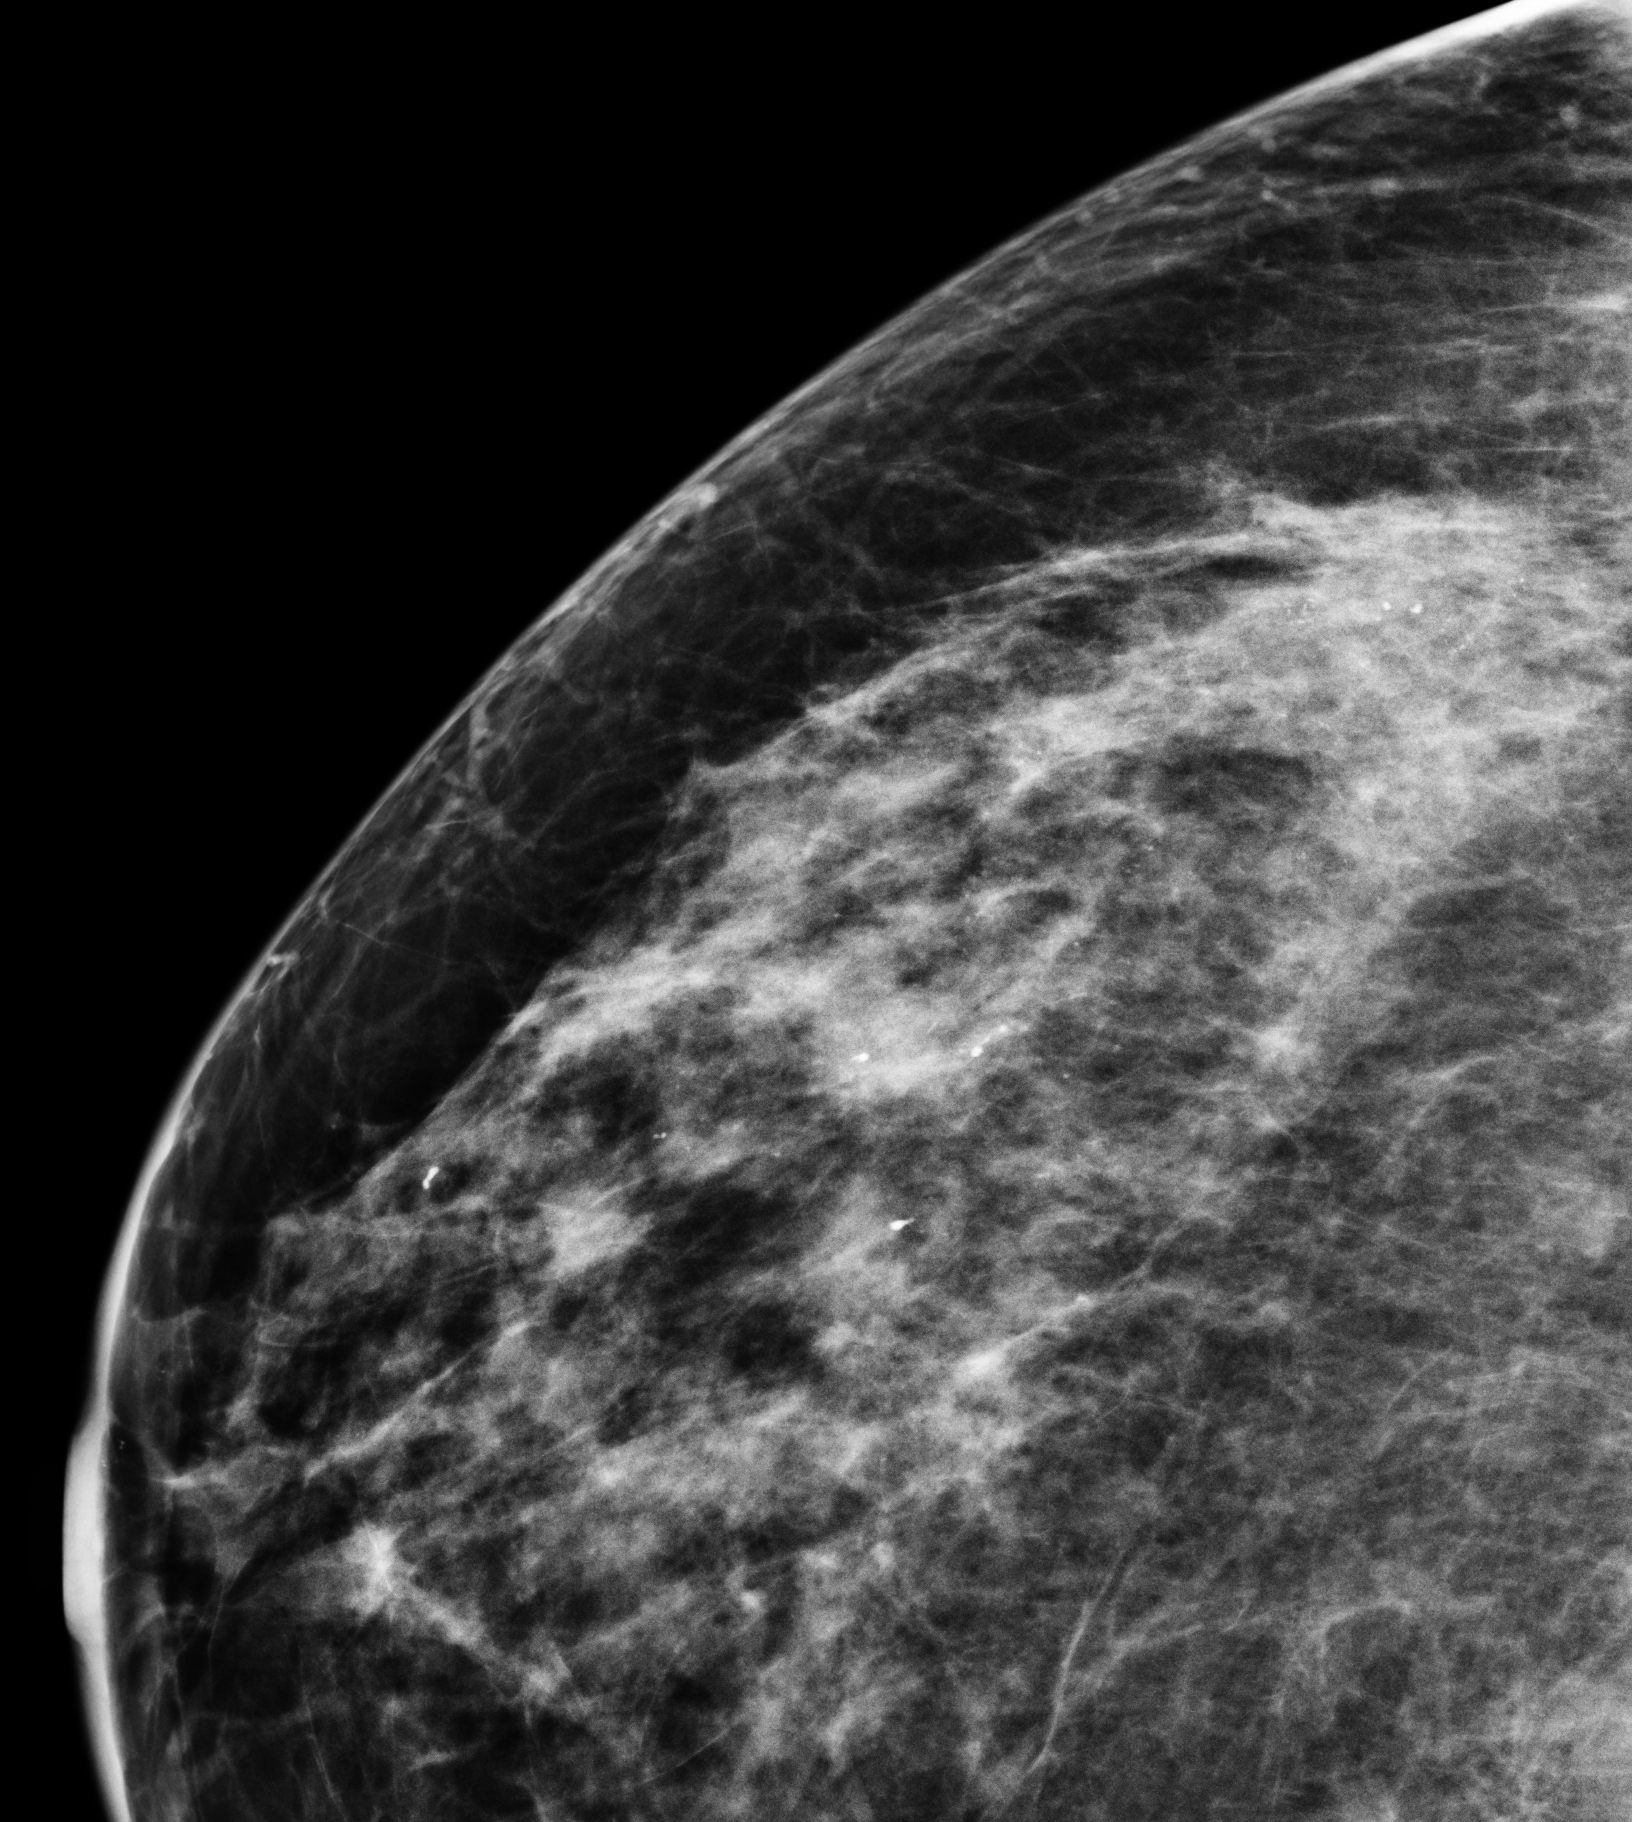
Cropped detail of a digital mammogram.
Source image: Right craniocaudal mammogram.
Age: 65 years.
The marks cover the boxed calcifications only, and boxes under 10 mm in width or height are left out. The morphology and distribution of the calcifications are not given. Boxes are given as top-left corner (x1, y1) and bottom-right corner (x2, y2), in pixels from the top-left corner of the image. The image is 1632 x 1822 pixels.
Marked calcifications: (x1=852, y1=531, x2=1597, y2=1225)